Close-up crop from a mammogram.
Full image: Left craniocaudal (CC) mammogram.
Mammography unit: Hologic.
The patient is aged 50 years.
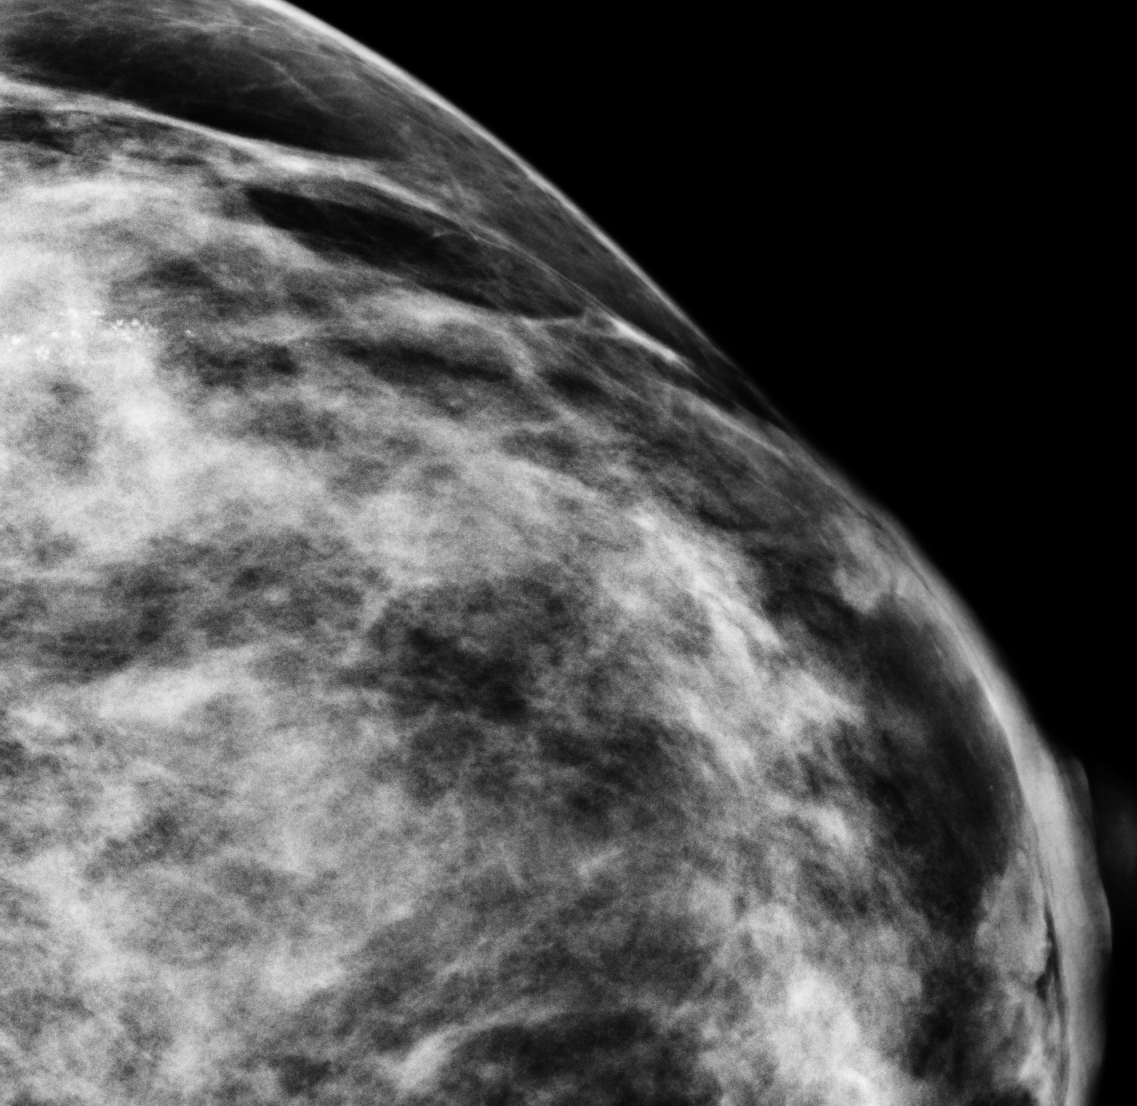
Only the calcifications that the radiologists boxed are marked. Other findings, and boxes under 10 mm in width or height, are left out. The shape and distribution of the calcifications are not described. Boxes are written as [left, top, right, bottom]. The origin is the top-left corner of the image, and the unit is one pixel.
Marked microcalcifications: [0, 175, 230, 450]